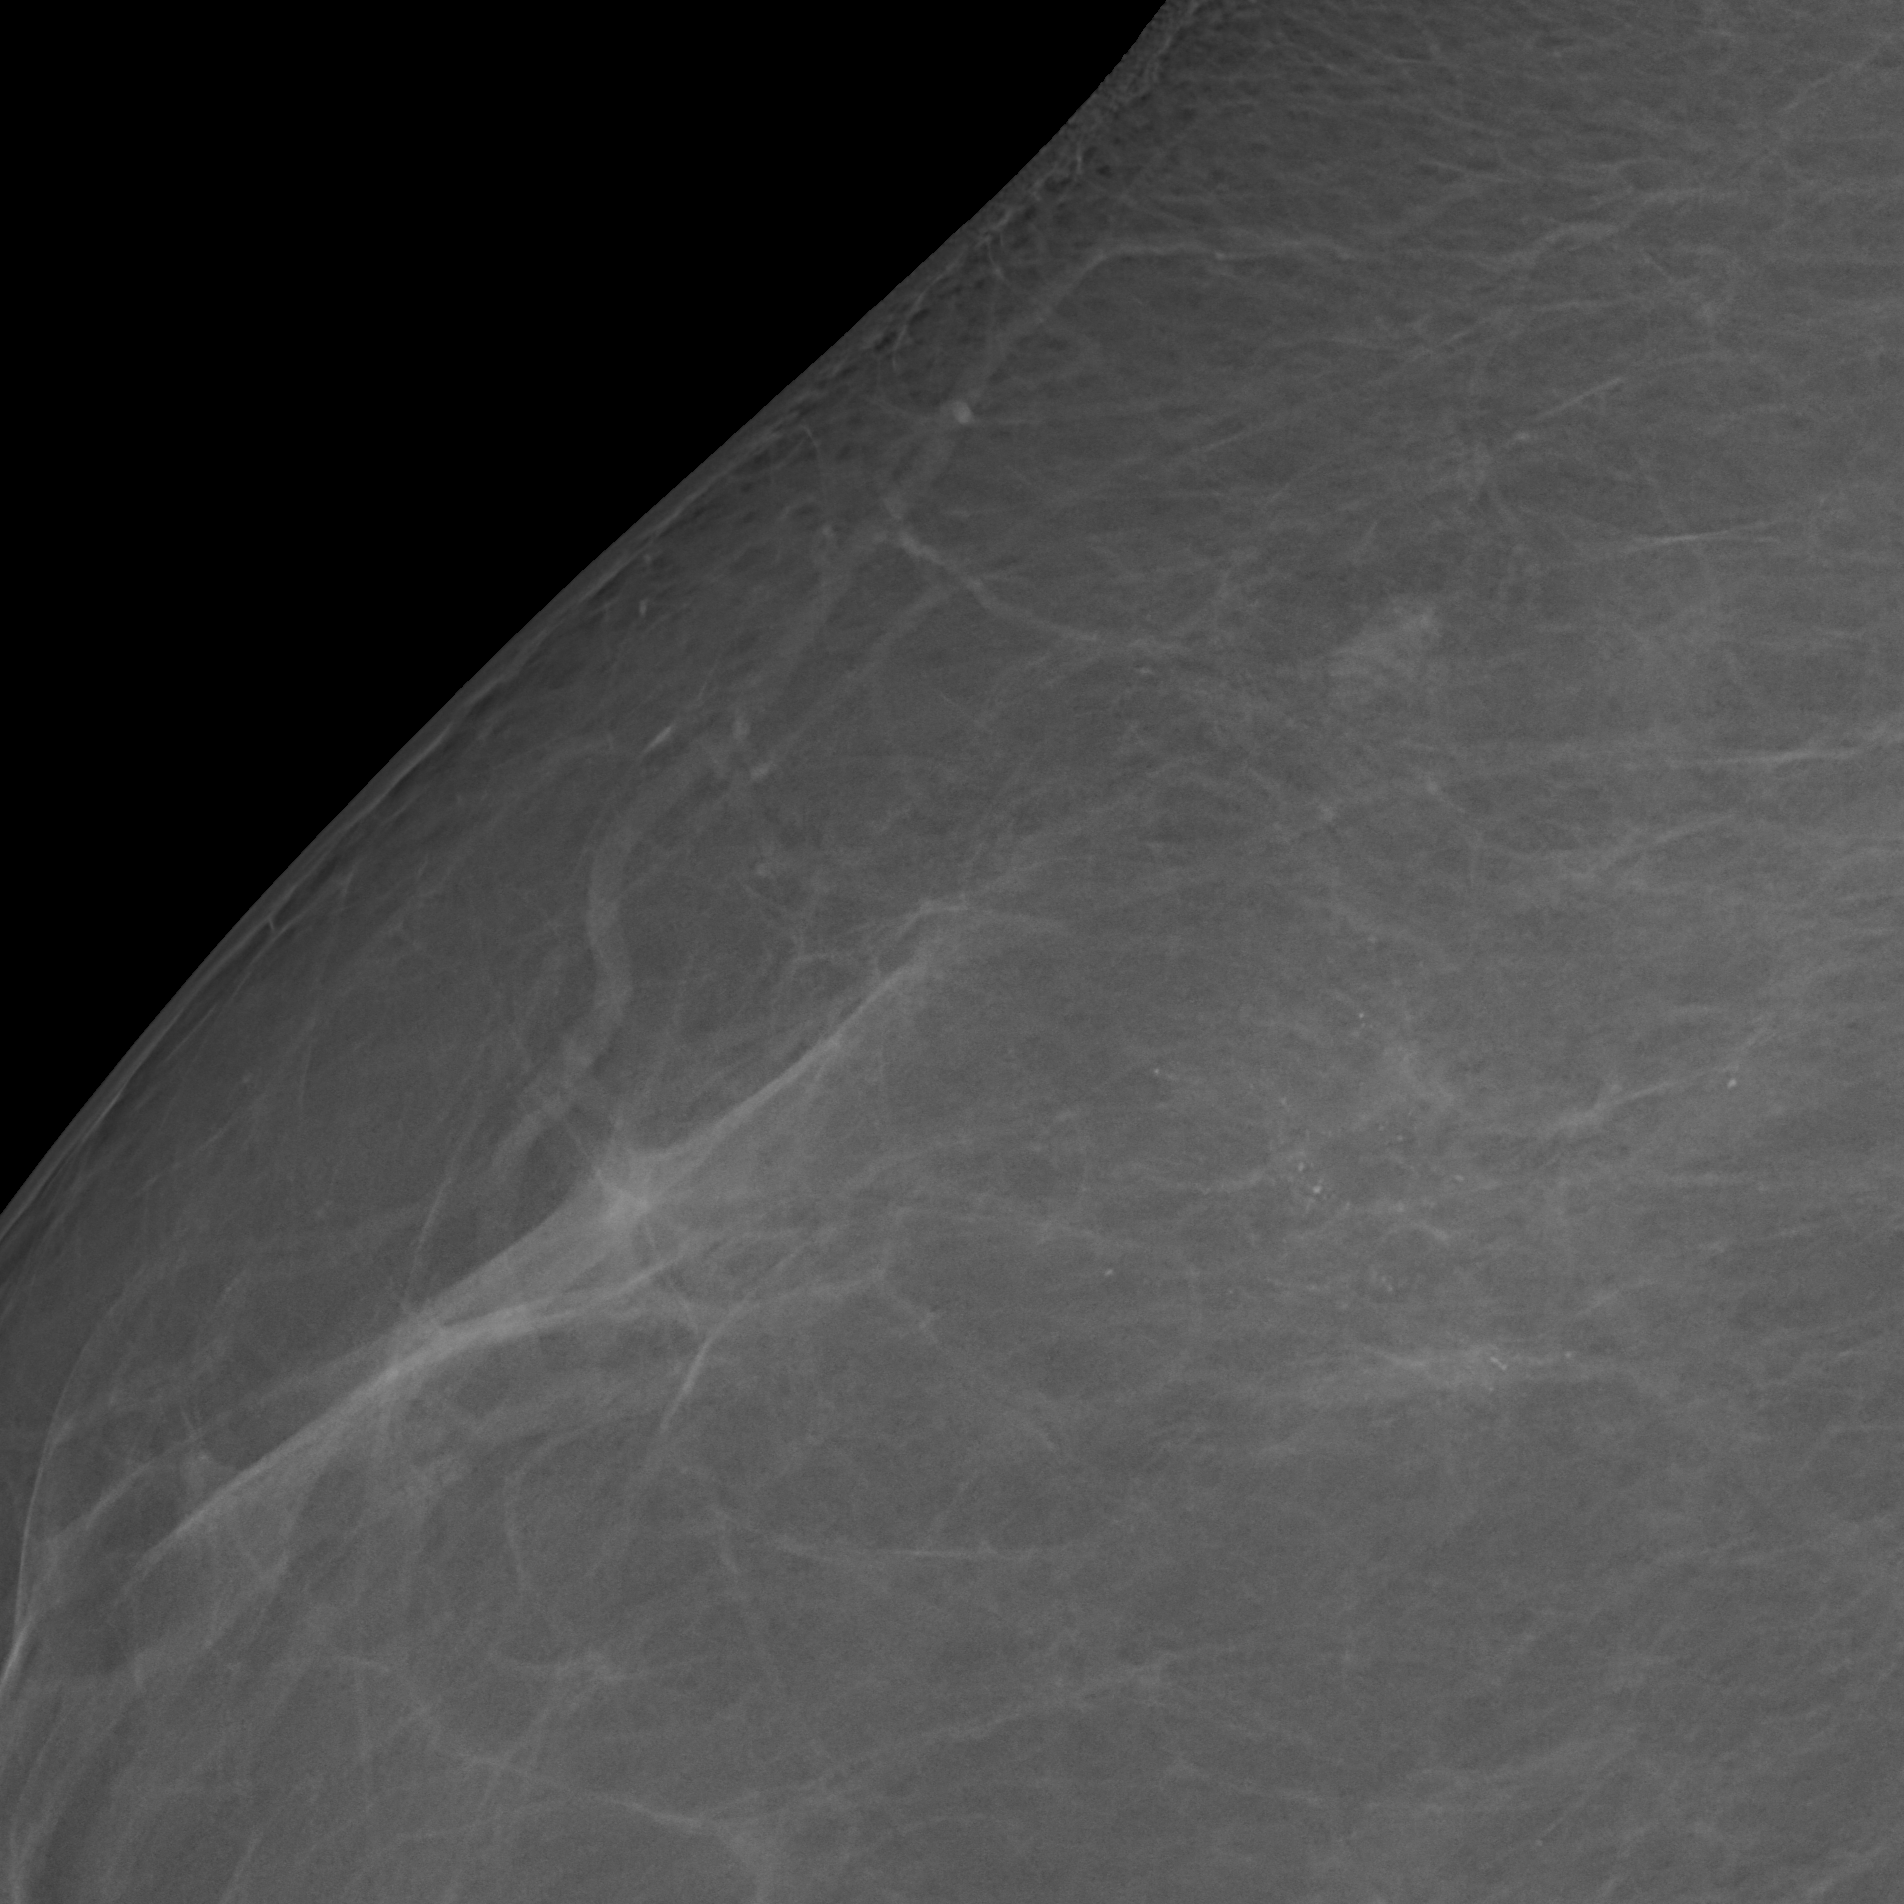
This image is cropped from a mammogram.
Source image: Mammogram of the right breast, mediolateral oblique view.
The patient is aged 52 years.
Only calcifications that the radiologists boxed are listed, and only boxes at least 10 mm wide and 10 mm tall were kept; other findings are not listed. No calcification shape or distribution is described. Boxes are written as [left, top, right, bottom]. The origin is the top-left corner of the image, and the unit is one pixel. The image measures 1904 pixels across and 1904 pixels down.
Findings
The radiologists marked calcifications: [996, 953, 1860, 1531].